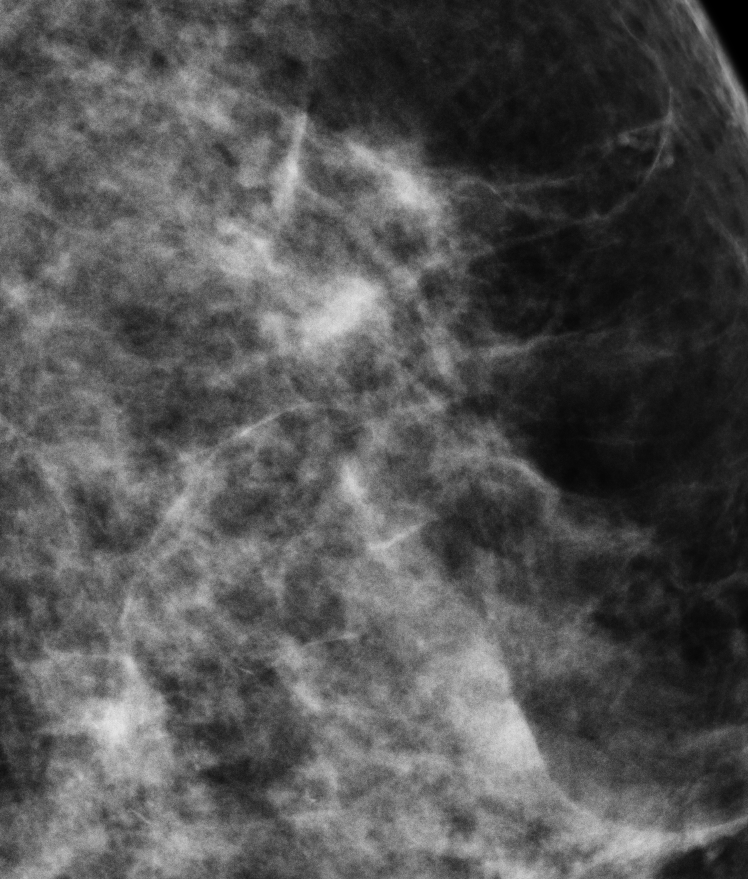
Cropped detail of a digital mammogram.
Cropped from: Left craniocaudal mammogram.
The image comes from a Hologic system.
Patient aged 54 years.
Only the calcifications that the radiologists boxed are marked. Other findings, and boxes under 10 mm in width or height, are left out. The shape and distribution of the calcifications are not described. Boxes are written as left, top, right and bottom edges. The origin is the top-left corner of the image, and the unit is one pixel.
{"finding": "microcalcifications", "boxes": [{"left": 57, "top": 668, "right": 234, "bottom": 843}]}